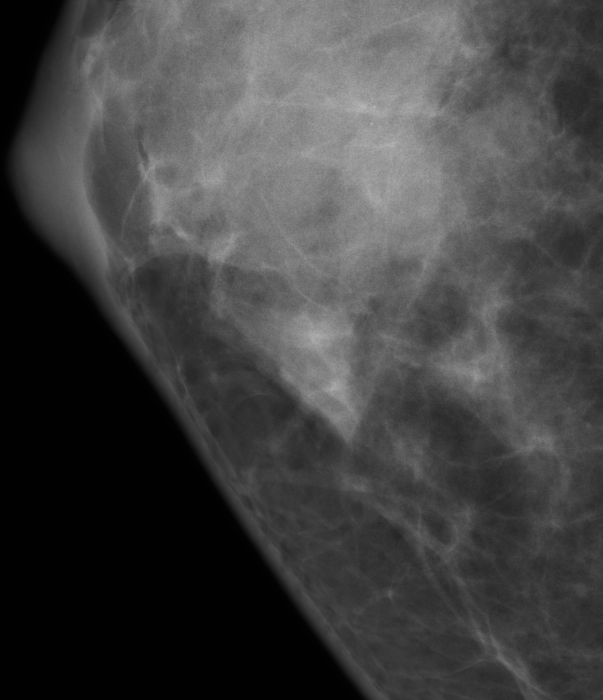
Part of a mammogram, cropped from the full view.
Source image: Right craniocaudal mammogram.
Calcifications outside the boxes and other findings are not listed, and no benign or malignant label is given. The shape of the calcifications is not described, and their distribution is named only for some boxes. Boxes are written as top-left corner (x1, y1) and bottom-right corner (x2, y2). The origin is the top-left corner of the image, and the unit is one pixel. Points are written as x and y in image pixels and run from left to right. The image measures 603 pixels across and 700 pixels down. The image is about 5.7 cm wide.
Marked: microcalcifications, at {"x1": 331, "y1": 74, "x2": 470, "y2": 218}.
The box measures about 13 x 14 mm (width x height).
The radiologists marked 4 calcifications individually, at {"x": 371, "y": 123}, {"x": 372, "y": 98}, {"x": 374, "y": 107}, {"x": 428, "y": 181}.